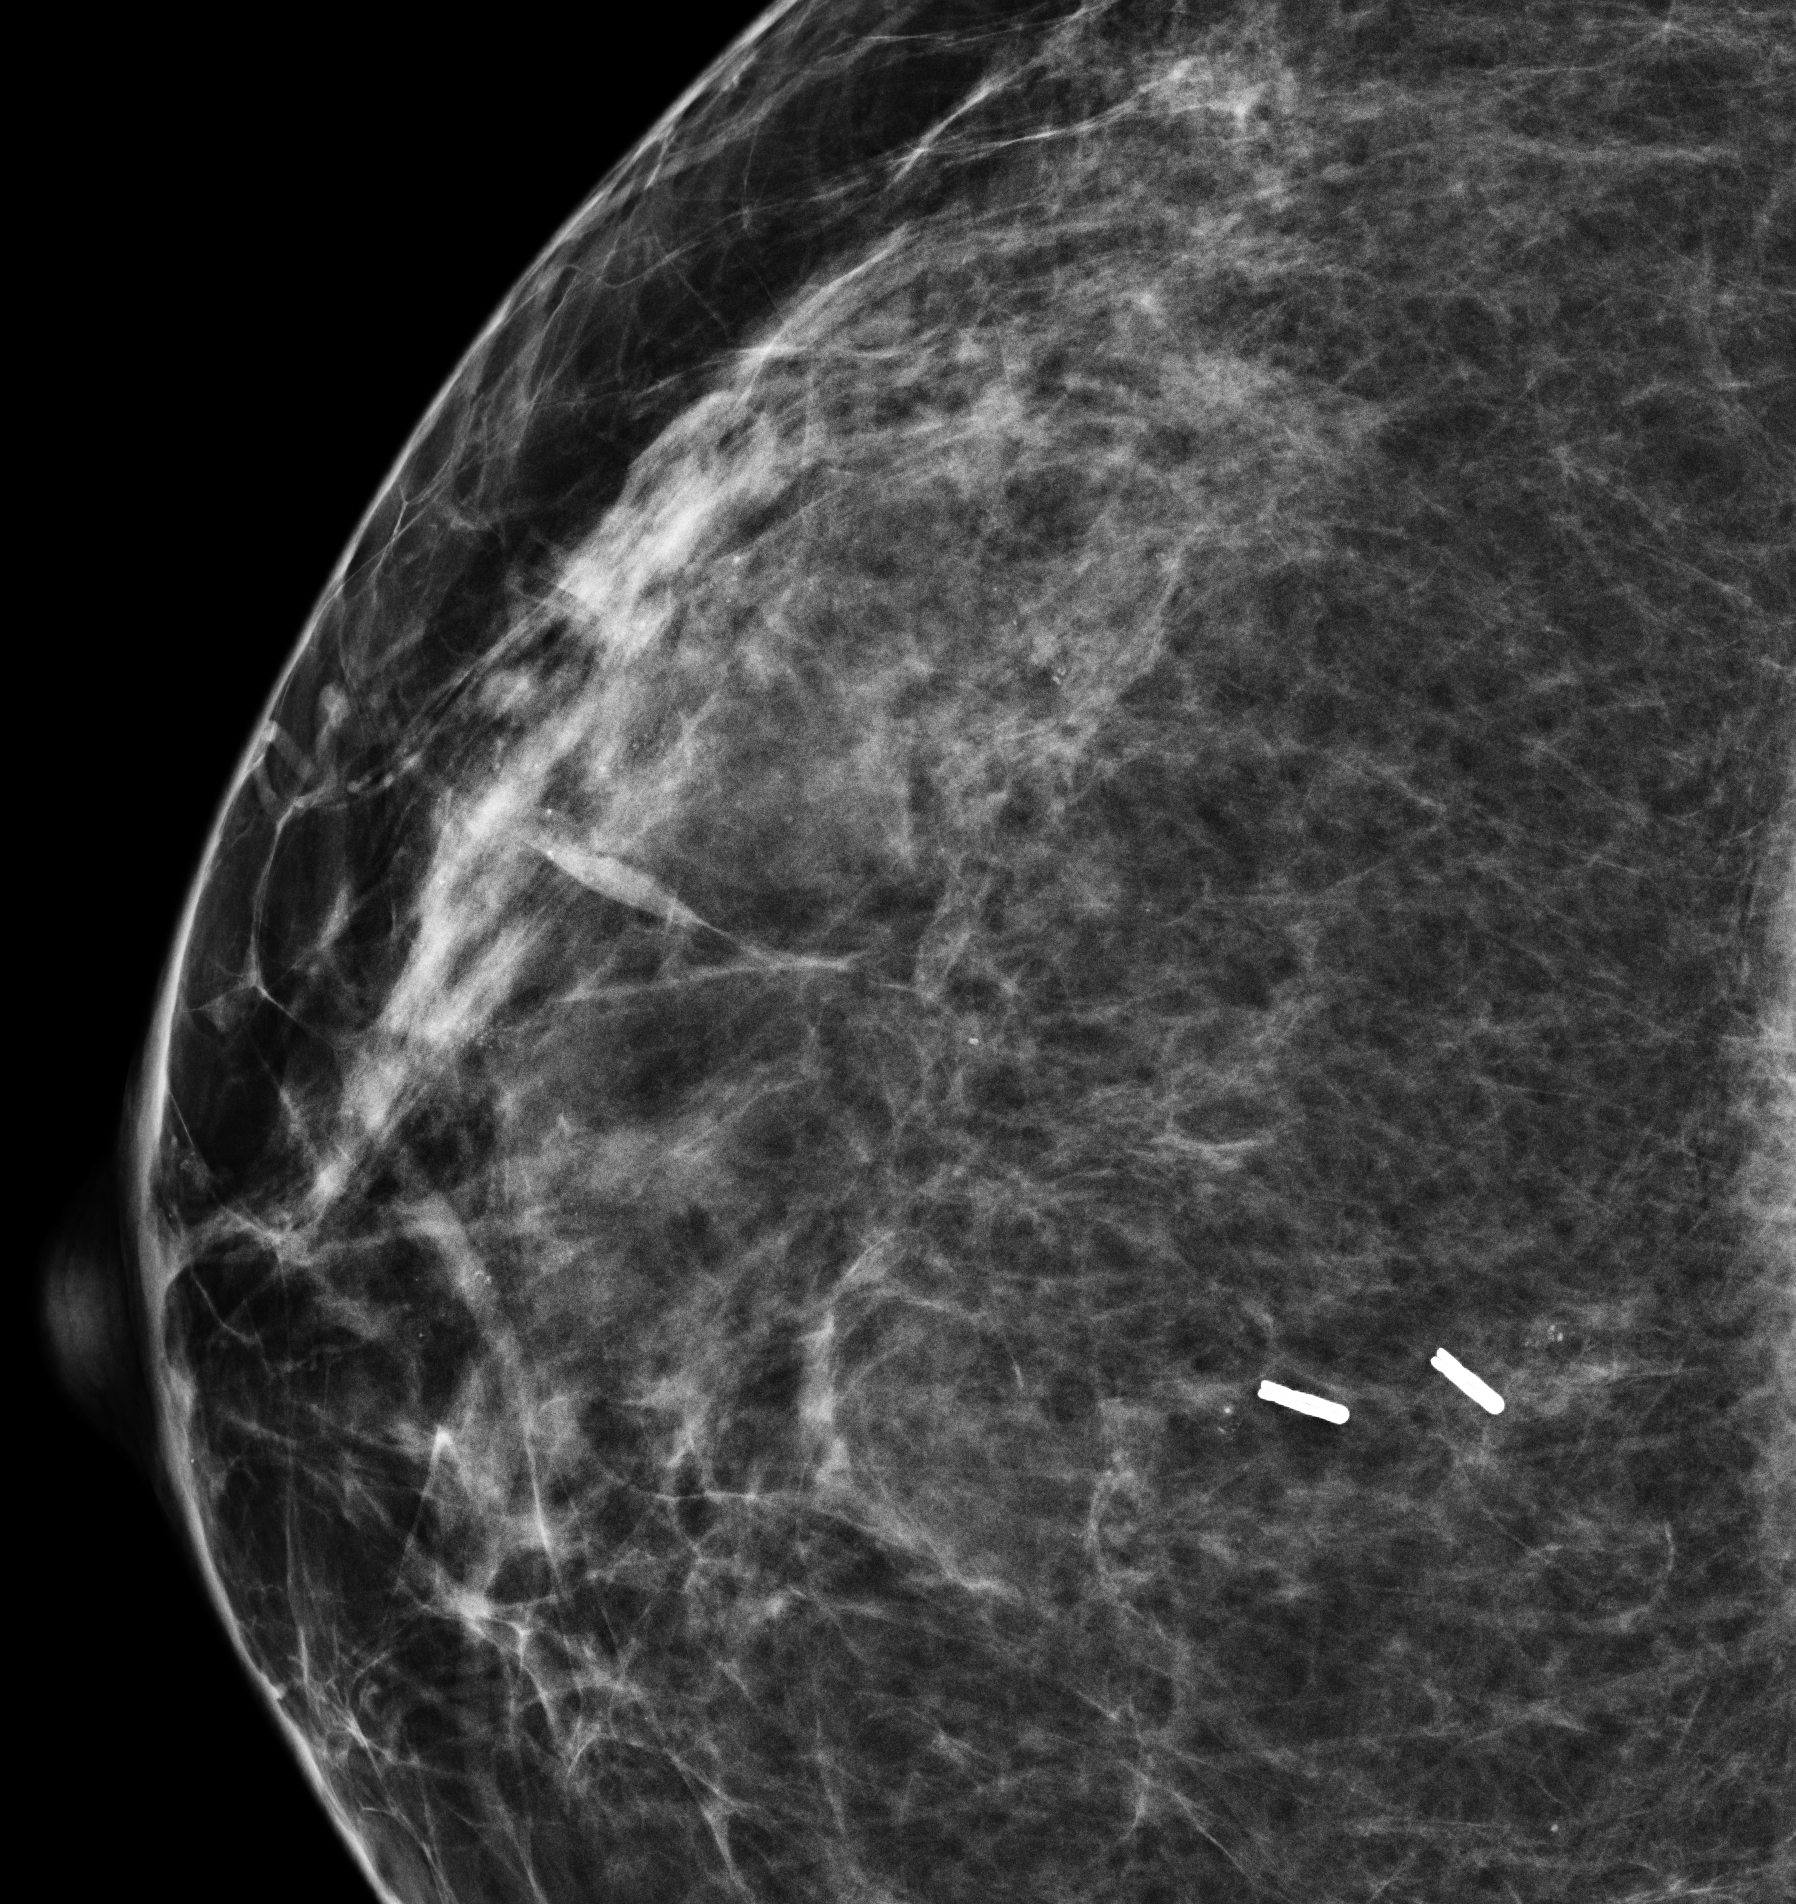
Part of a mammogram, cropped from the full view.
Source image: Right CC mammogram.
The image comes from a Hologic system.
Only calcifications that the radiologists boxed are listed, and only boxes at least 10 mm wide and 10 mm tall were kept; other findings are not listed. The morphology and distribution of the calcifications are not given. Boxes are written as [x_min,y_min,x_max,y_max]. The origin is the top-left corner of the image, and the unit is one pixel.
{"finding": "microcalcifications", "boxes": [[397,543,969,851]]}